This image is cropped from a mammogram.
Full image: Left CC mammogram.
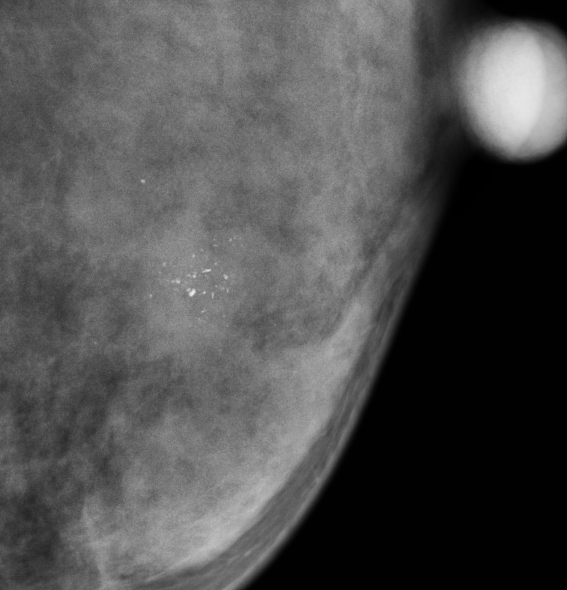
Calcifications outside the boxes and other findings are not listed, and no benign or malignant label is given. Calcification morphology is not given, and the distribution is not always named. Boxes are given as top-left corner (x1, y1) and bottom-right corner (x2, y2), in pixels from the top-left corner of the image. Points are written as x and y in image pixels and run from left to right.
In the image, one box marks a cluster of microcalcifications, at {"x1": 128, "y1": 219, "x2": 270, "y2": 330}.
18 individual microcalcifications are marked: {"x": 150, "y": 295}, {"x": 164, "y": 264}, {"x": 177, "y": 281}, {"x": 188, "y": 275}, {"x": 192, "y": 293}, {"x": 193, "y": 255}, {"x": 194, "y": 276}, {"x": 201, "y": 249}, {"x": 203, "y": 311}, {"x": 204, "y": 292}, {"x": 207, "y": 270}, {"x": 212, "y": 295}, {"x": 214, "y": 239}, {"x": 215, "y": 245}, {"x": 216, "y": 263}, {"x": 226, "y": 277}, {"x": 227, "y": 290}, {"x": 230, "y": 240}.